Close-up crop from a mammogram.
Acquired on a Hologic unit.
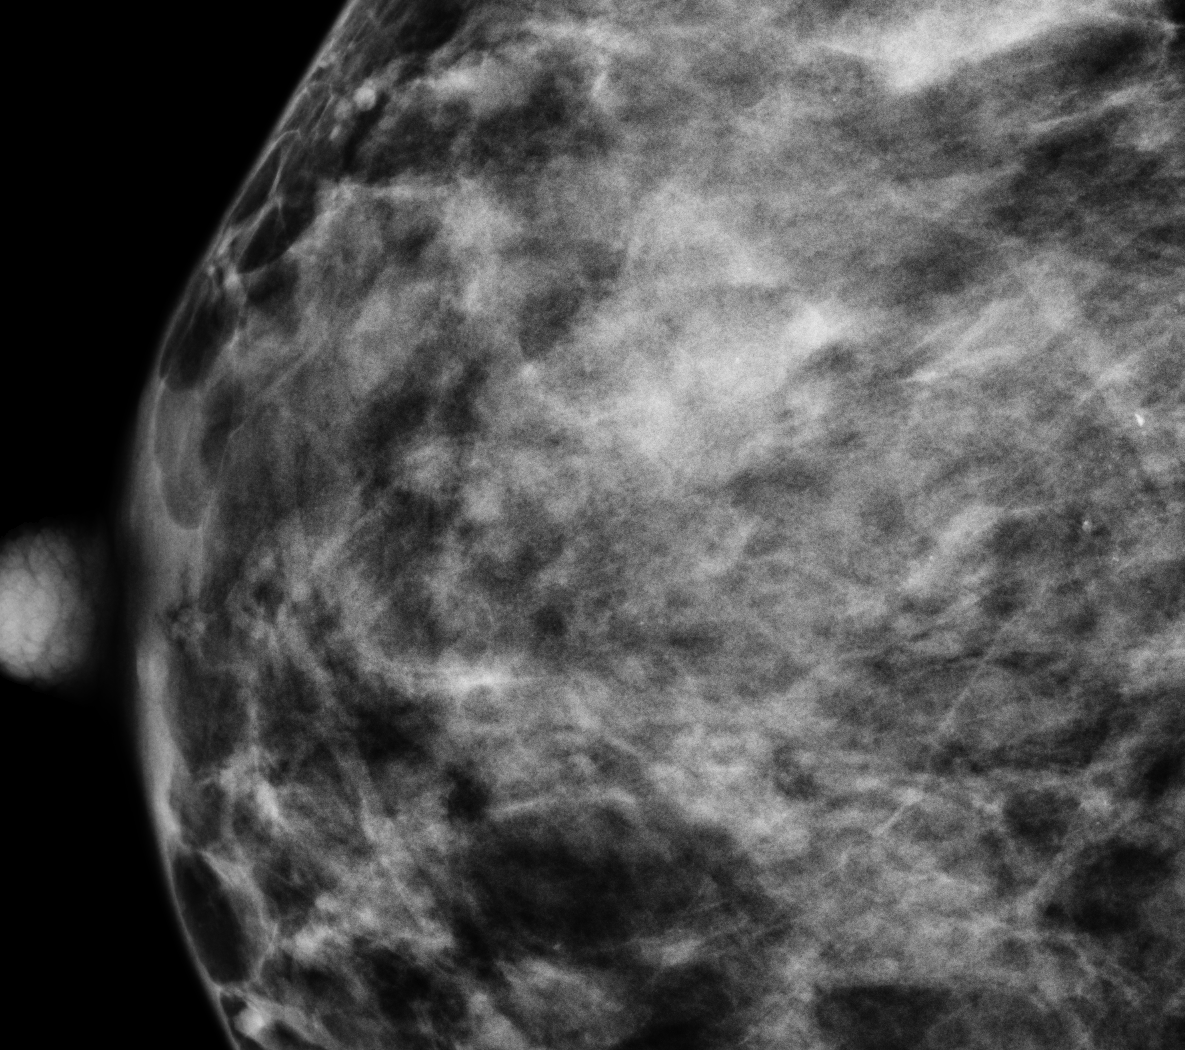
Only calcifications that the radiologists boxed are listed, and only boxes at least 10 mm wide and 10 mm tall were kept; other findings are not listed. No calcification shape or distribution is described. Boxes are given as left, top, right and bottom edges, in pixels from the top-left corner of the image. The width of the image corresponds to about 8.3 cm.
The radiologists marked microcalcifications: {"left": 877, "top": 369, "right": 1185, "bottom": 687}.
The box measures about 22 x 22 mm (width x height).